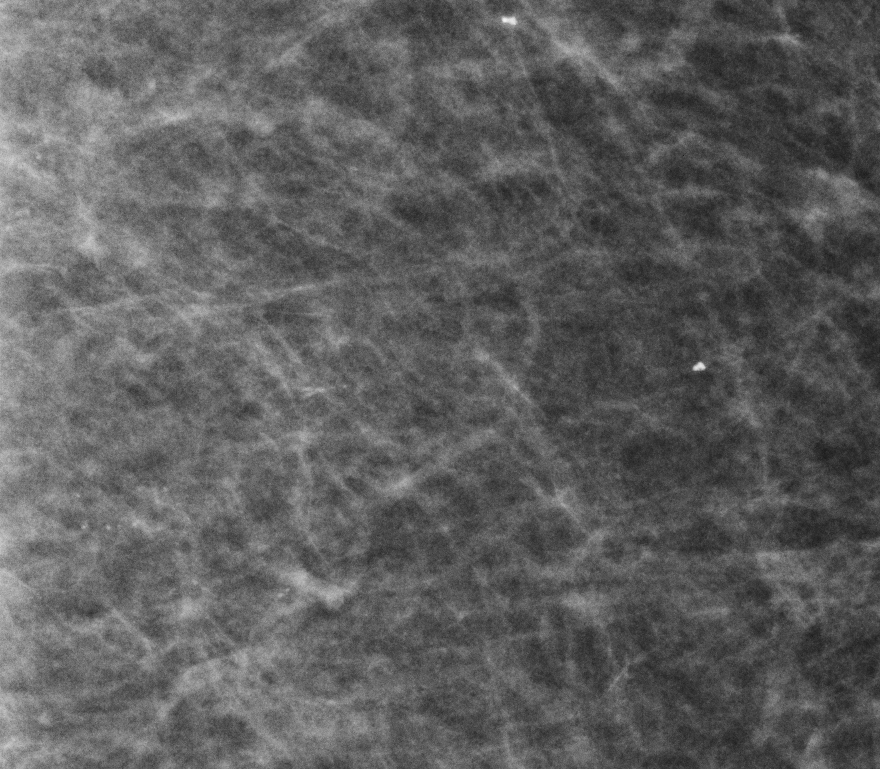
Part of a mammogram, cropped from the full view.
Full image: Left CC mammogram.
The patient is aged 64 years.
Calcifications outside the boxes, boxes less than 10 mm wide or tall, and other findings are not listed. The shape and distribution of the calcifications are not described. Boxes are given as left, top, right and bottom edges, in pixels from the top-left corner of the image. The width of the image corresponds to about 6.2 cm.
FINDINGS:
In the image, one box marks microcalcifications, at (left=53, top=459, right=274, bottom=611).
The box measures about 15 x 11 mm (width x height).